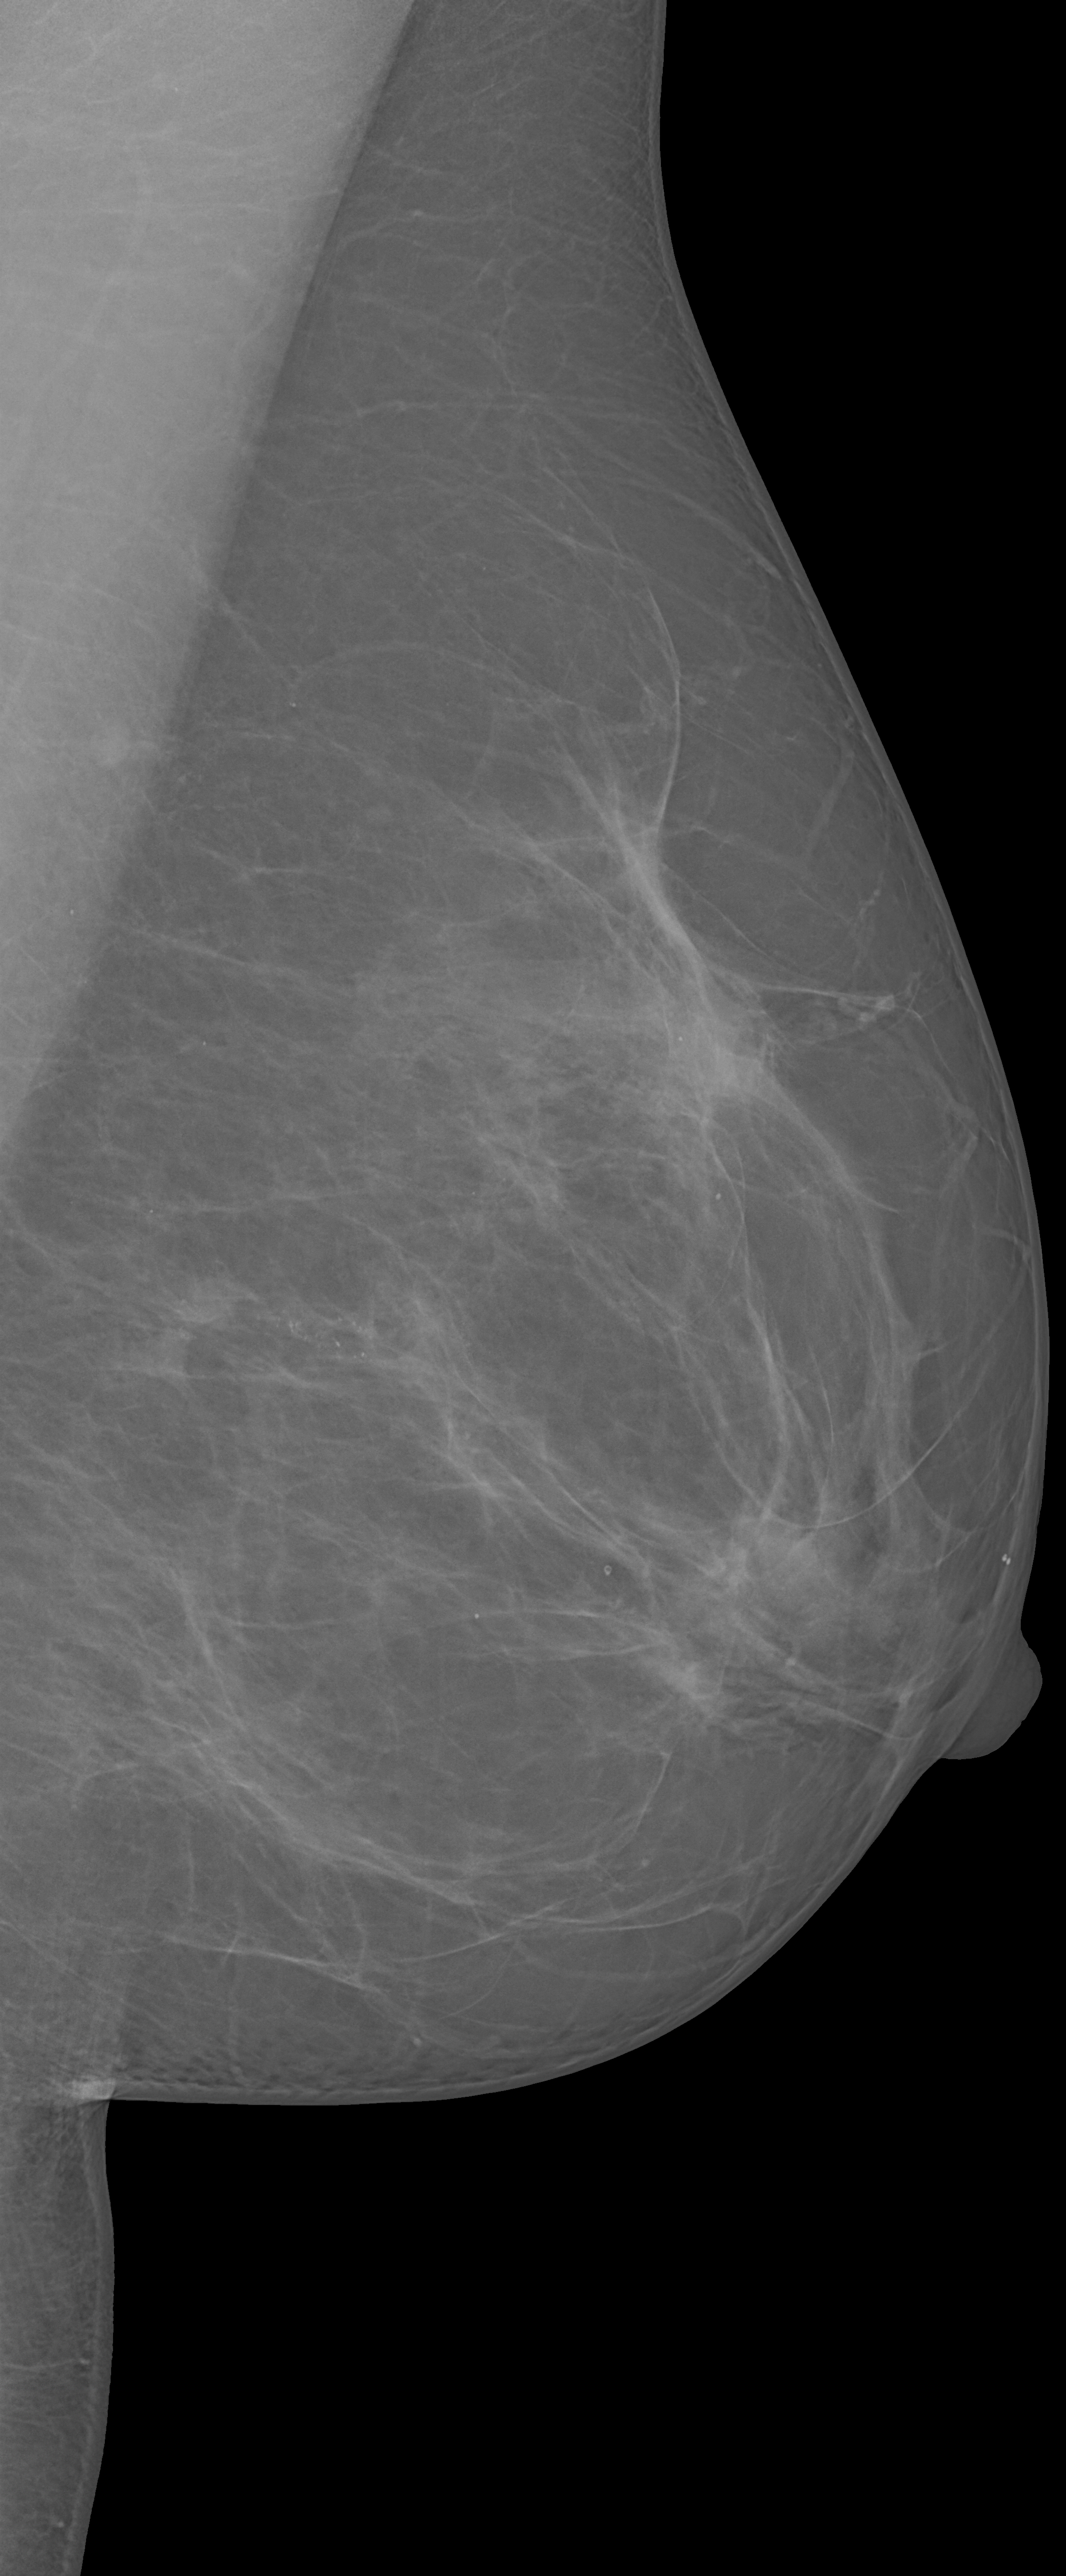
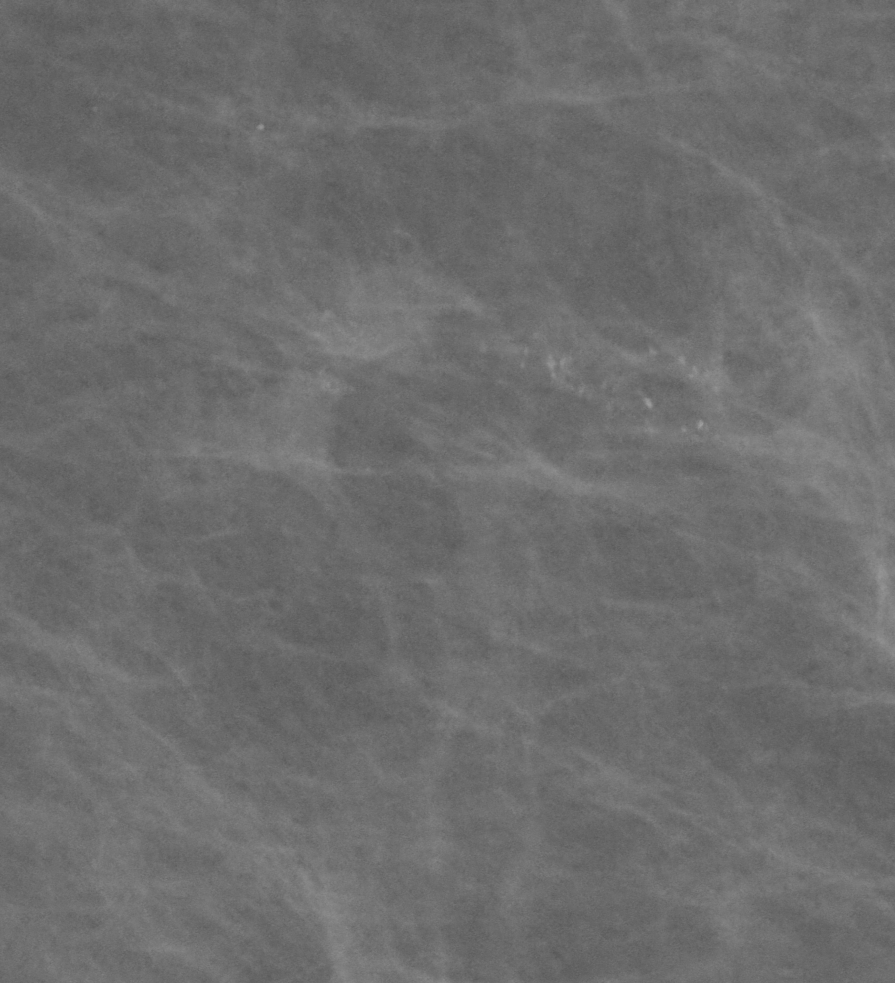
Mammogram of the left breast, MLO view.
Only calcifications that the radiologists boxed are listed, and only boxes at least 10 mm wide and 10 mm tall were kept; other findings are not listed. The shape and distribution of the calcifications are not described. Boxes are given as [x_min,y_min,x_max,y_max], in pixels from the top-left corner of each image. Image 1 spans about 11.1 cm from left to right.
{"image": 1, "finding": "microcalcifications", "boxes": [[163,1279,389,1388]], "box_sizes": ["24 x 11 mm"]}
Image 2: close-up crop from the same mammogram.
{"image": 2, "finding": "microcalcifications", "boxes": [[284,268,755,494]]}